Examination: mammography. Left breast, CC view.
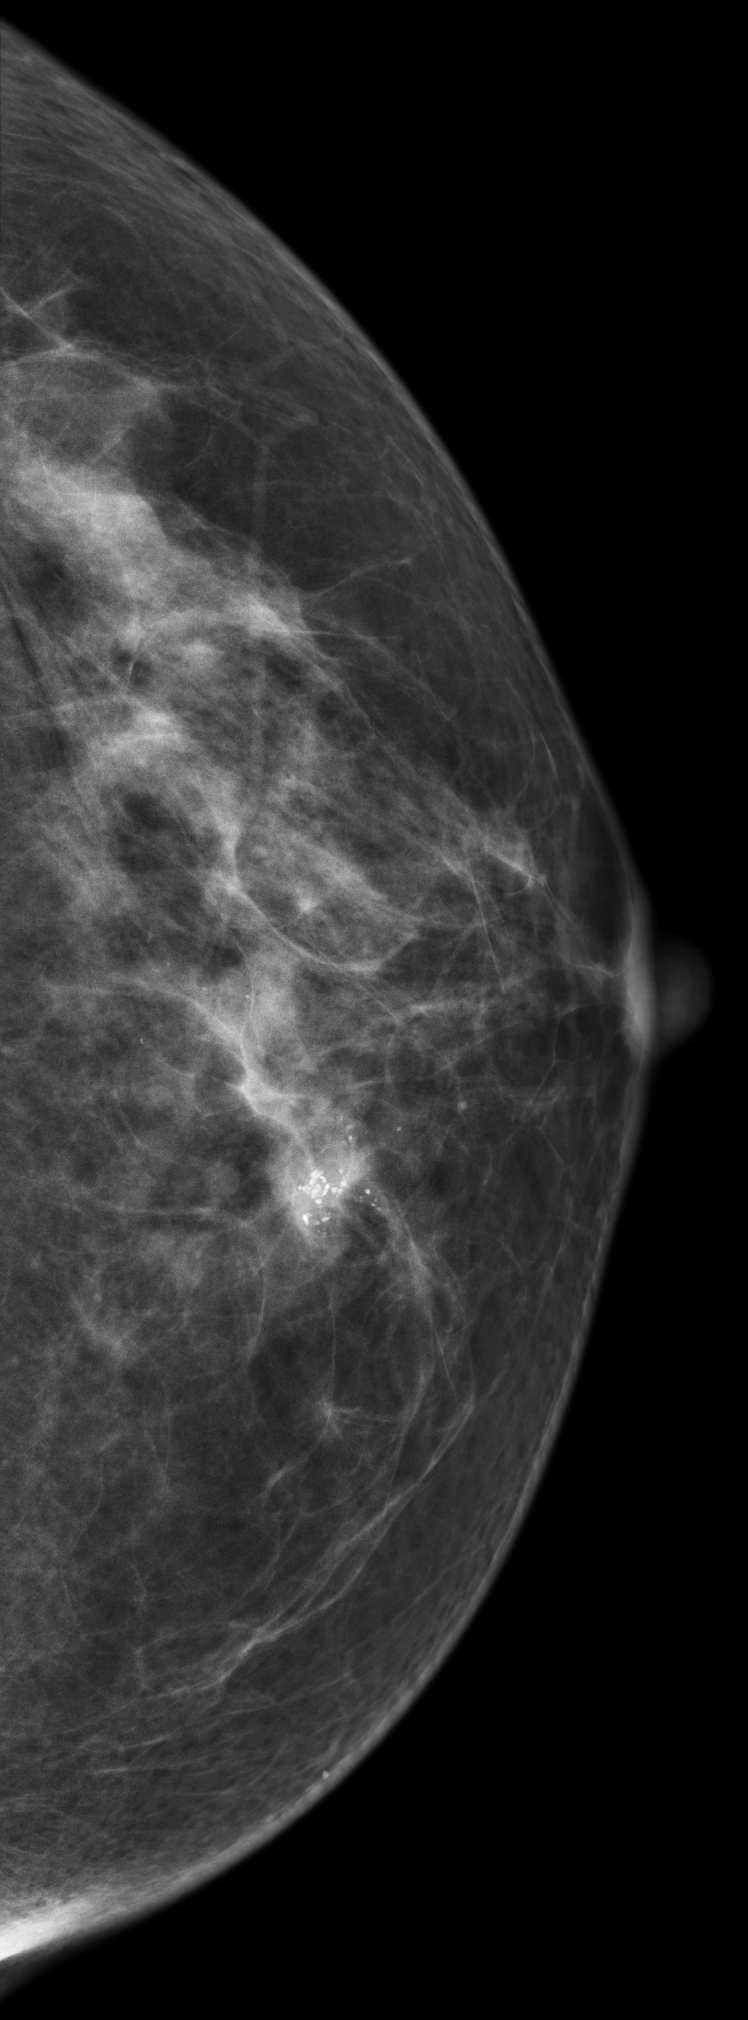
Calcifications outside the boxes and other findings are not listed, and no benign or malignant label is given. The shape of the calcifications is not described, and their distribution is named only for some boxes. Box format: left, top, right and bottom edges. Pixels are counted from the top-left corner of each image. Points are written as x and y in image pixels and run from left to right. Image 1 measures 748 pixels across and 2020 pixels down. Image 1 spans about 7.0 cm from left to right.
Marked microcalcifications in image 1: (left=274, top=1110, right=412, bottom=1238)
Box size (width x height): about 13 x 12 mm
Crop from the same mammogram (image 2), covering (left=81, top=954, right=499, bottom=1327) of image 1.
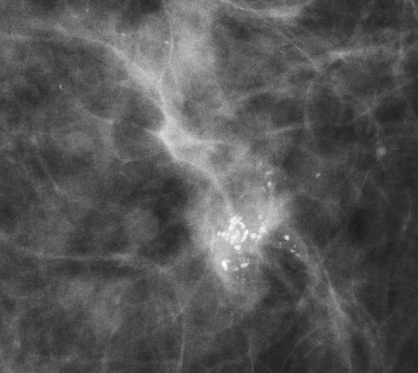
Marked microcalcifications in image 2: (left=193, top=156, right=331, bottom=284)
Number of individually marked calcifications in image 2: 22
Positions: (x=222, y=234); (x=224, y=264); (x=230, y=228); (x=232, y=220); (x=234, y=237); (x=235, y=269); (x=237, y=232); (x=237, y=247); (x=242, y=224); (x=243, y=265); (x=244, y=237); (x=246, y=232); (x=253, y=236); (x=259, y=236); (x=260, y=217); (x=262, y=228); (x=267, y=173); (x=269, y=183); (x=286, y=237); (x=292, y=250); (x=298, y=255); (x=317, y=175)